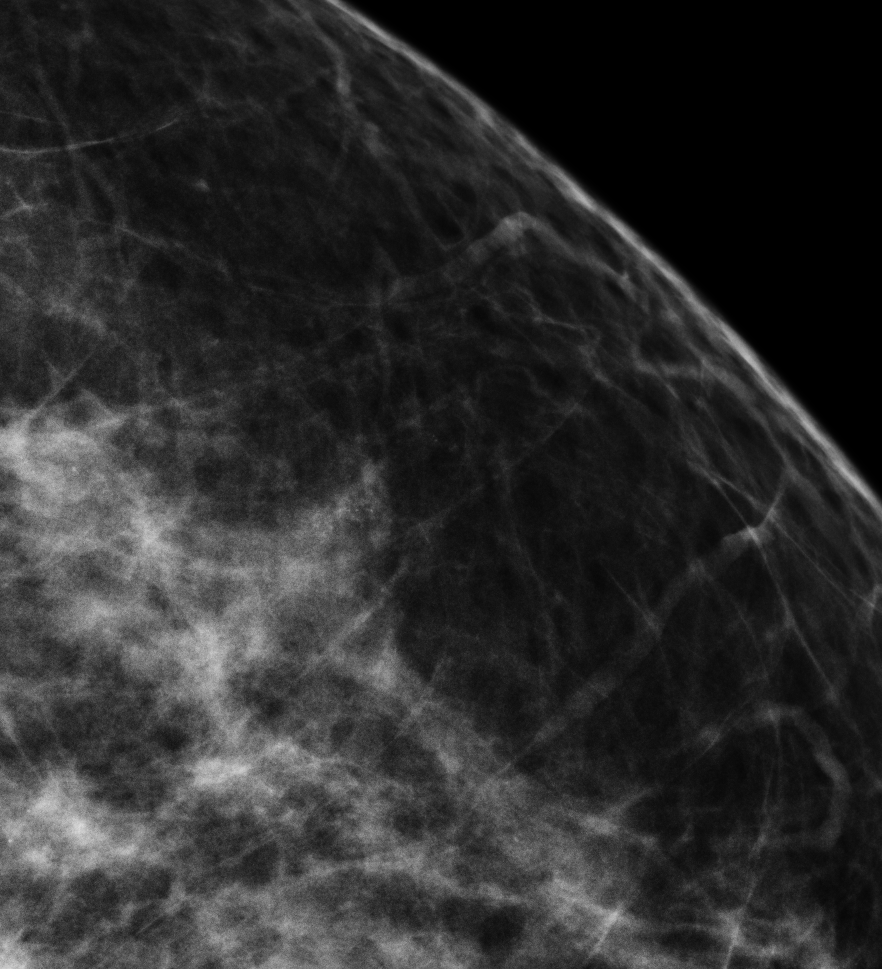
Part of a mammogram, cropped from the full view.
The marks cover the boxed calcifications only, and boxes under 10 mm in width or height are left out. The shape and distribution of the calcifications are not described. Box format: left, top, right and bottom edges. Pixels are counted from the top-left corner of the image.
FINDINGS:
Calcifications are marked (one box): {"left": 275, "top": 418, "right": 443, "bottom": 602}.